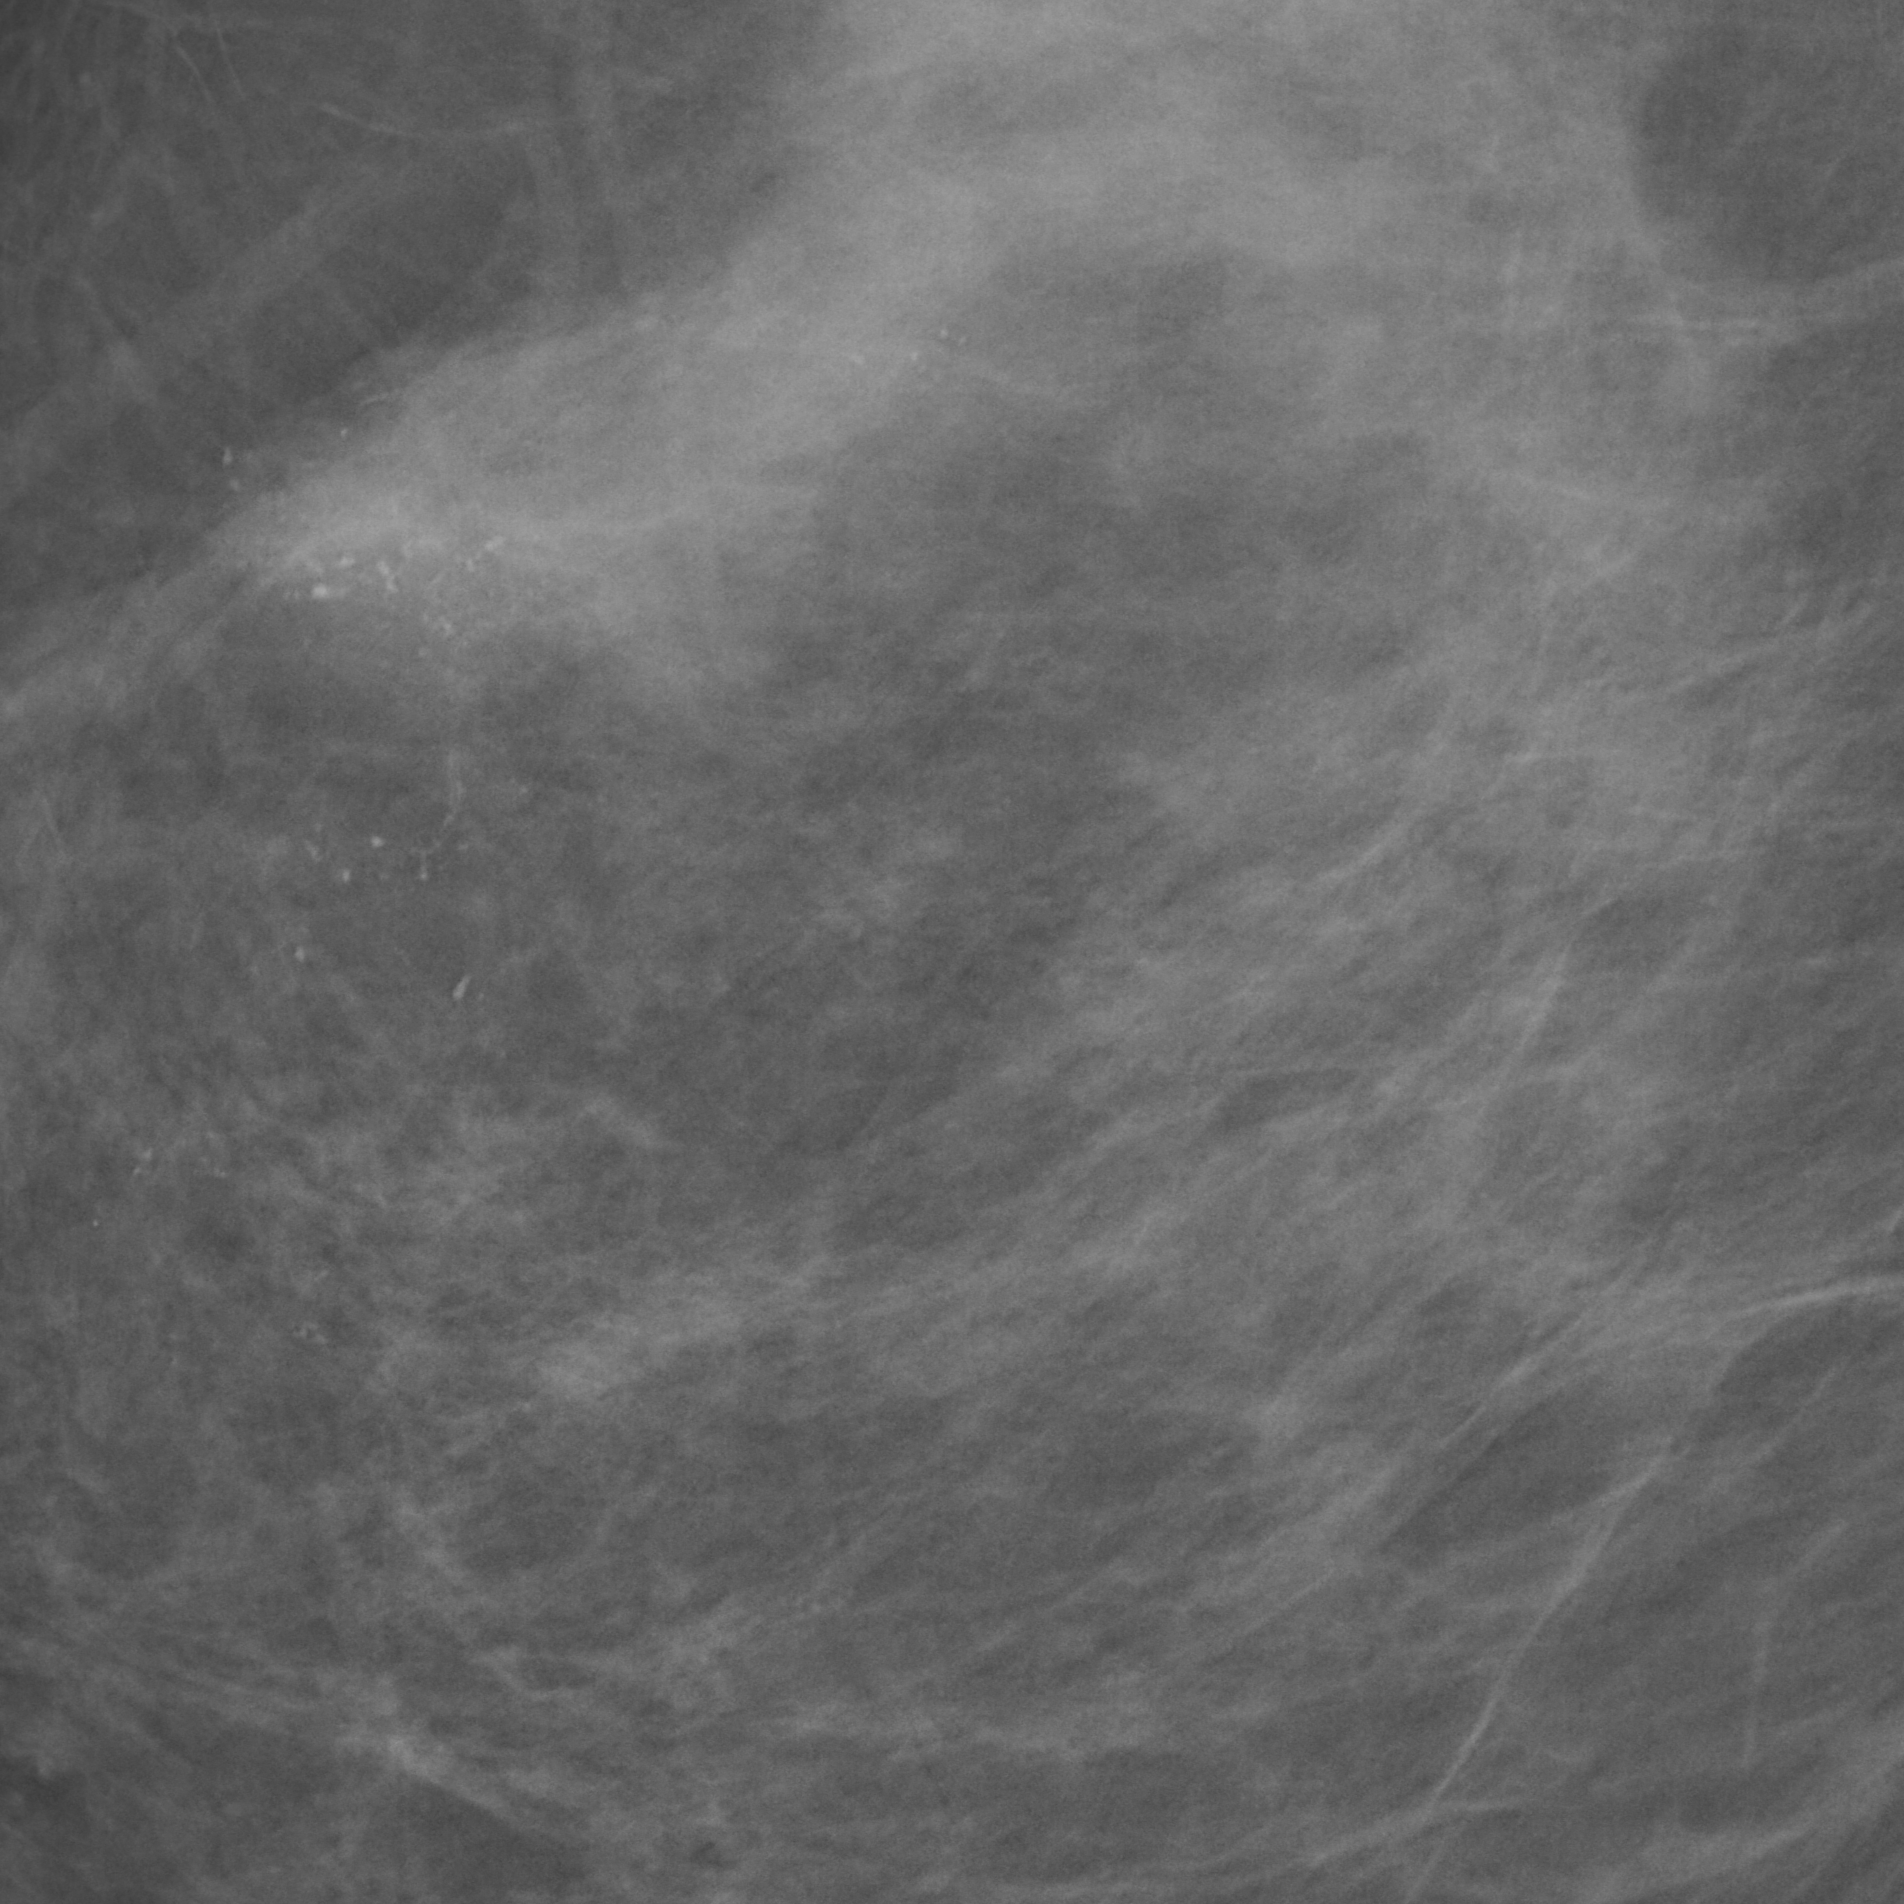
Close-up crop from a mammogram.
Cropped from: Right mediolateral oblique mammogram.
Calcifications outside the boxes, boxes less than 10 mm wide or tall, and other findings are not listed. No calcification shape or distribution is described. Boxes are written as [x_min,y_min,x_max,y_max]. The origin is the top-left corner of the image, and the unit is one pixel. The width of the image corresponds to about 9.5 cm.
Marked microcalcifications: [83,330,1002,1398]
Box size (width x height): about 46 x 53 mm